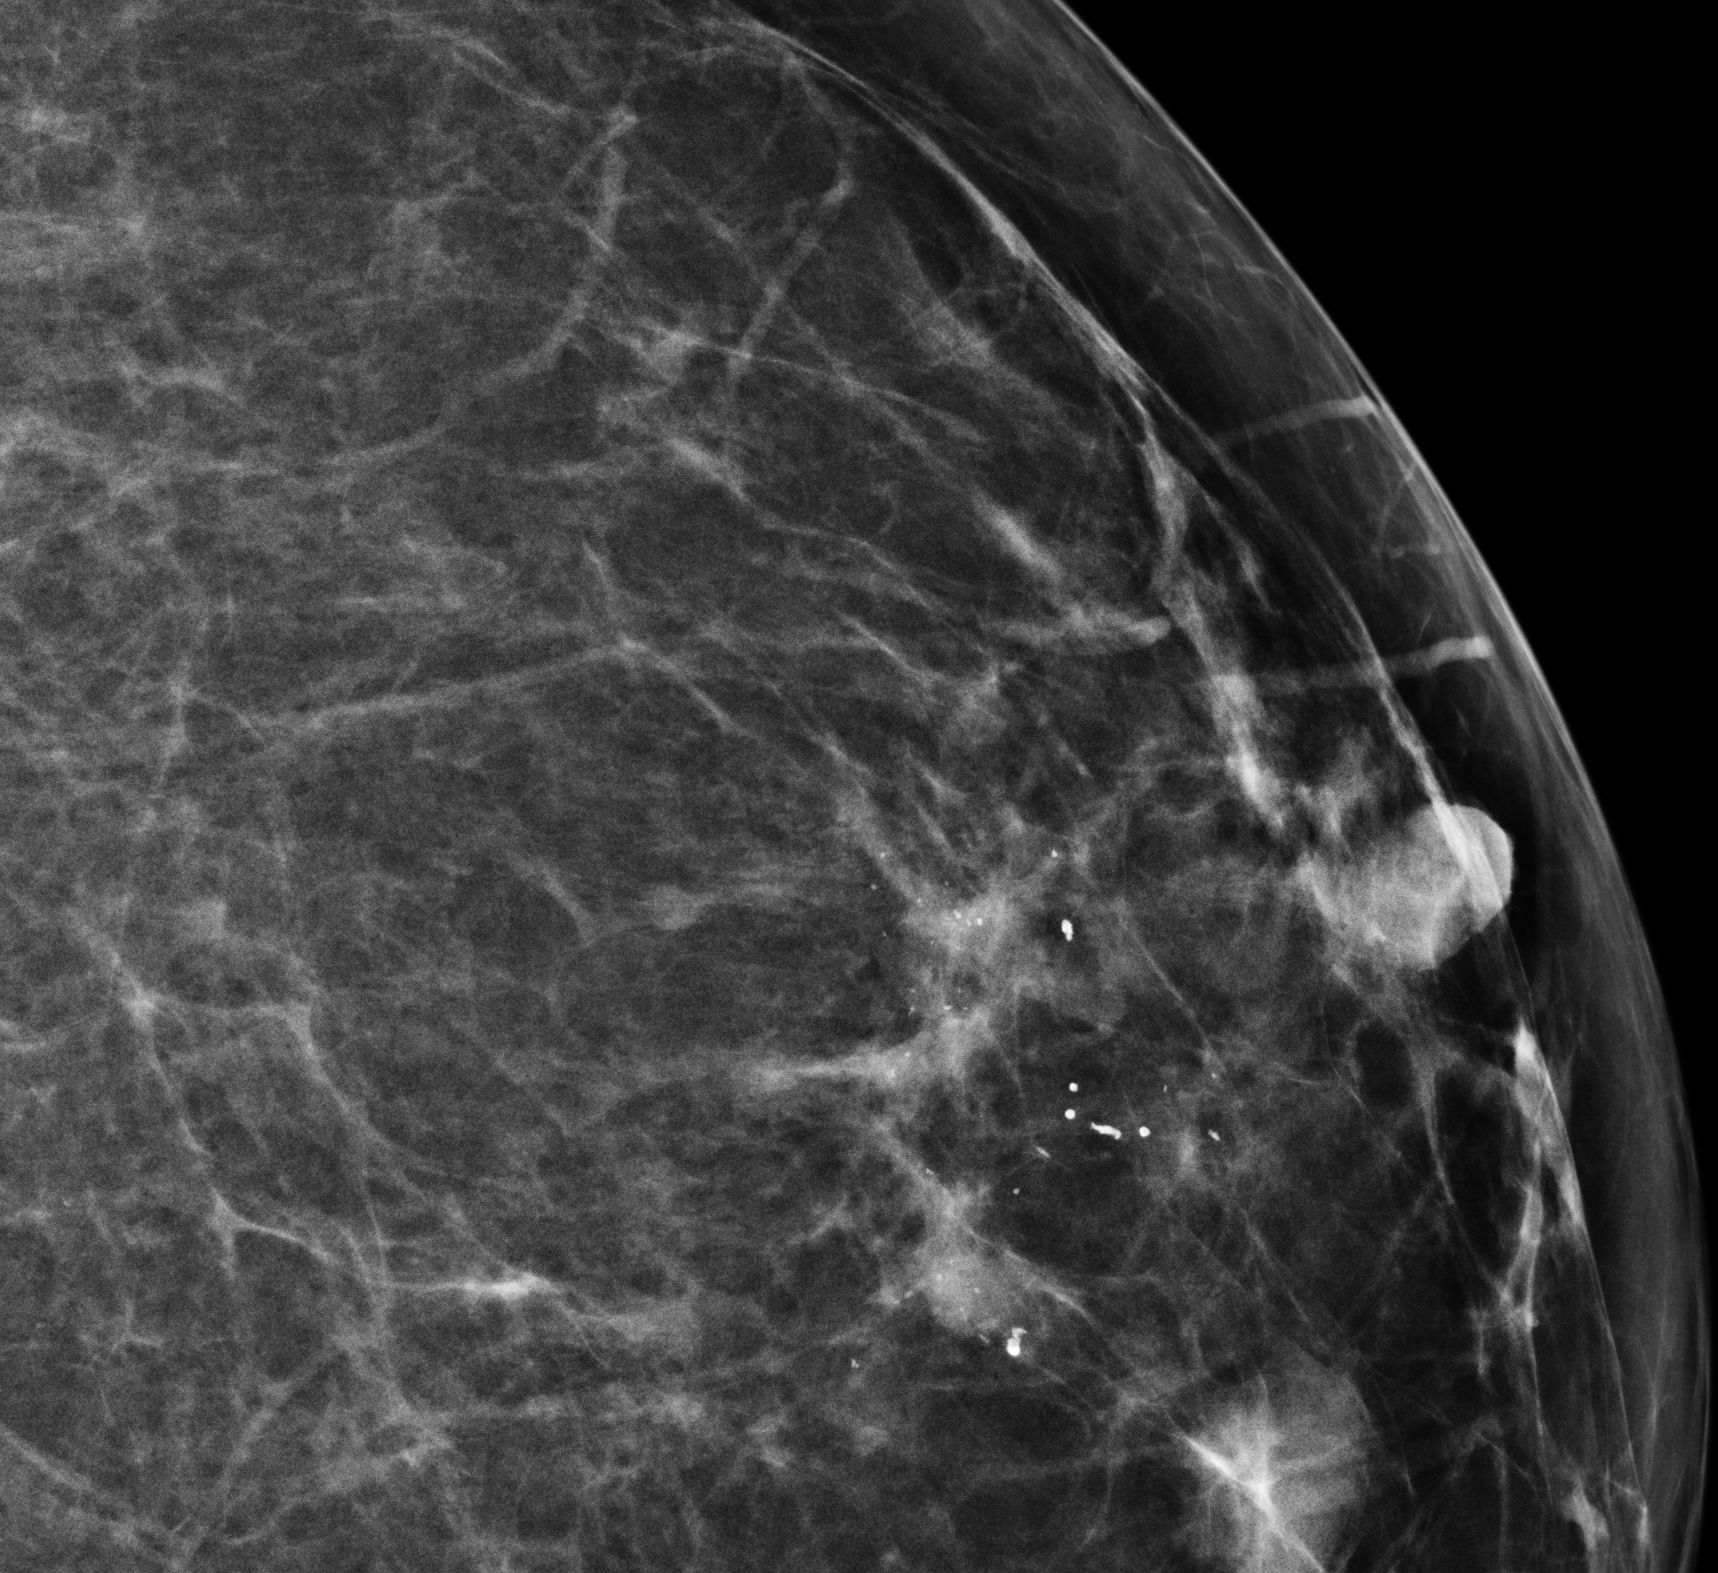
Close-up crop from a mammogram.
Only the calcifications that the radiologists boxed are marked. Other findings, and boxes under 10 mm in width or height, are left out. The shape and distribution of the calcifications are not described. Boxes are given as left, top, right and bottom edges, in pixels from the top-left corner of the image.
Marked microcalcifications: (left=855, top=807, right=1267, bottom=1359)